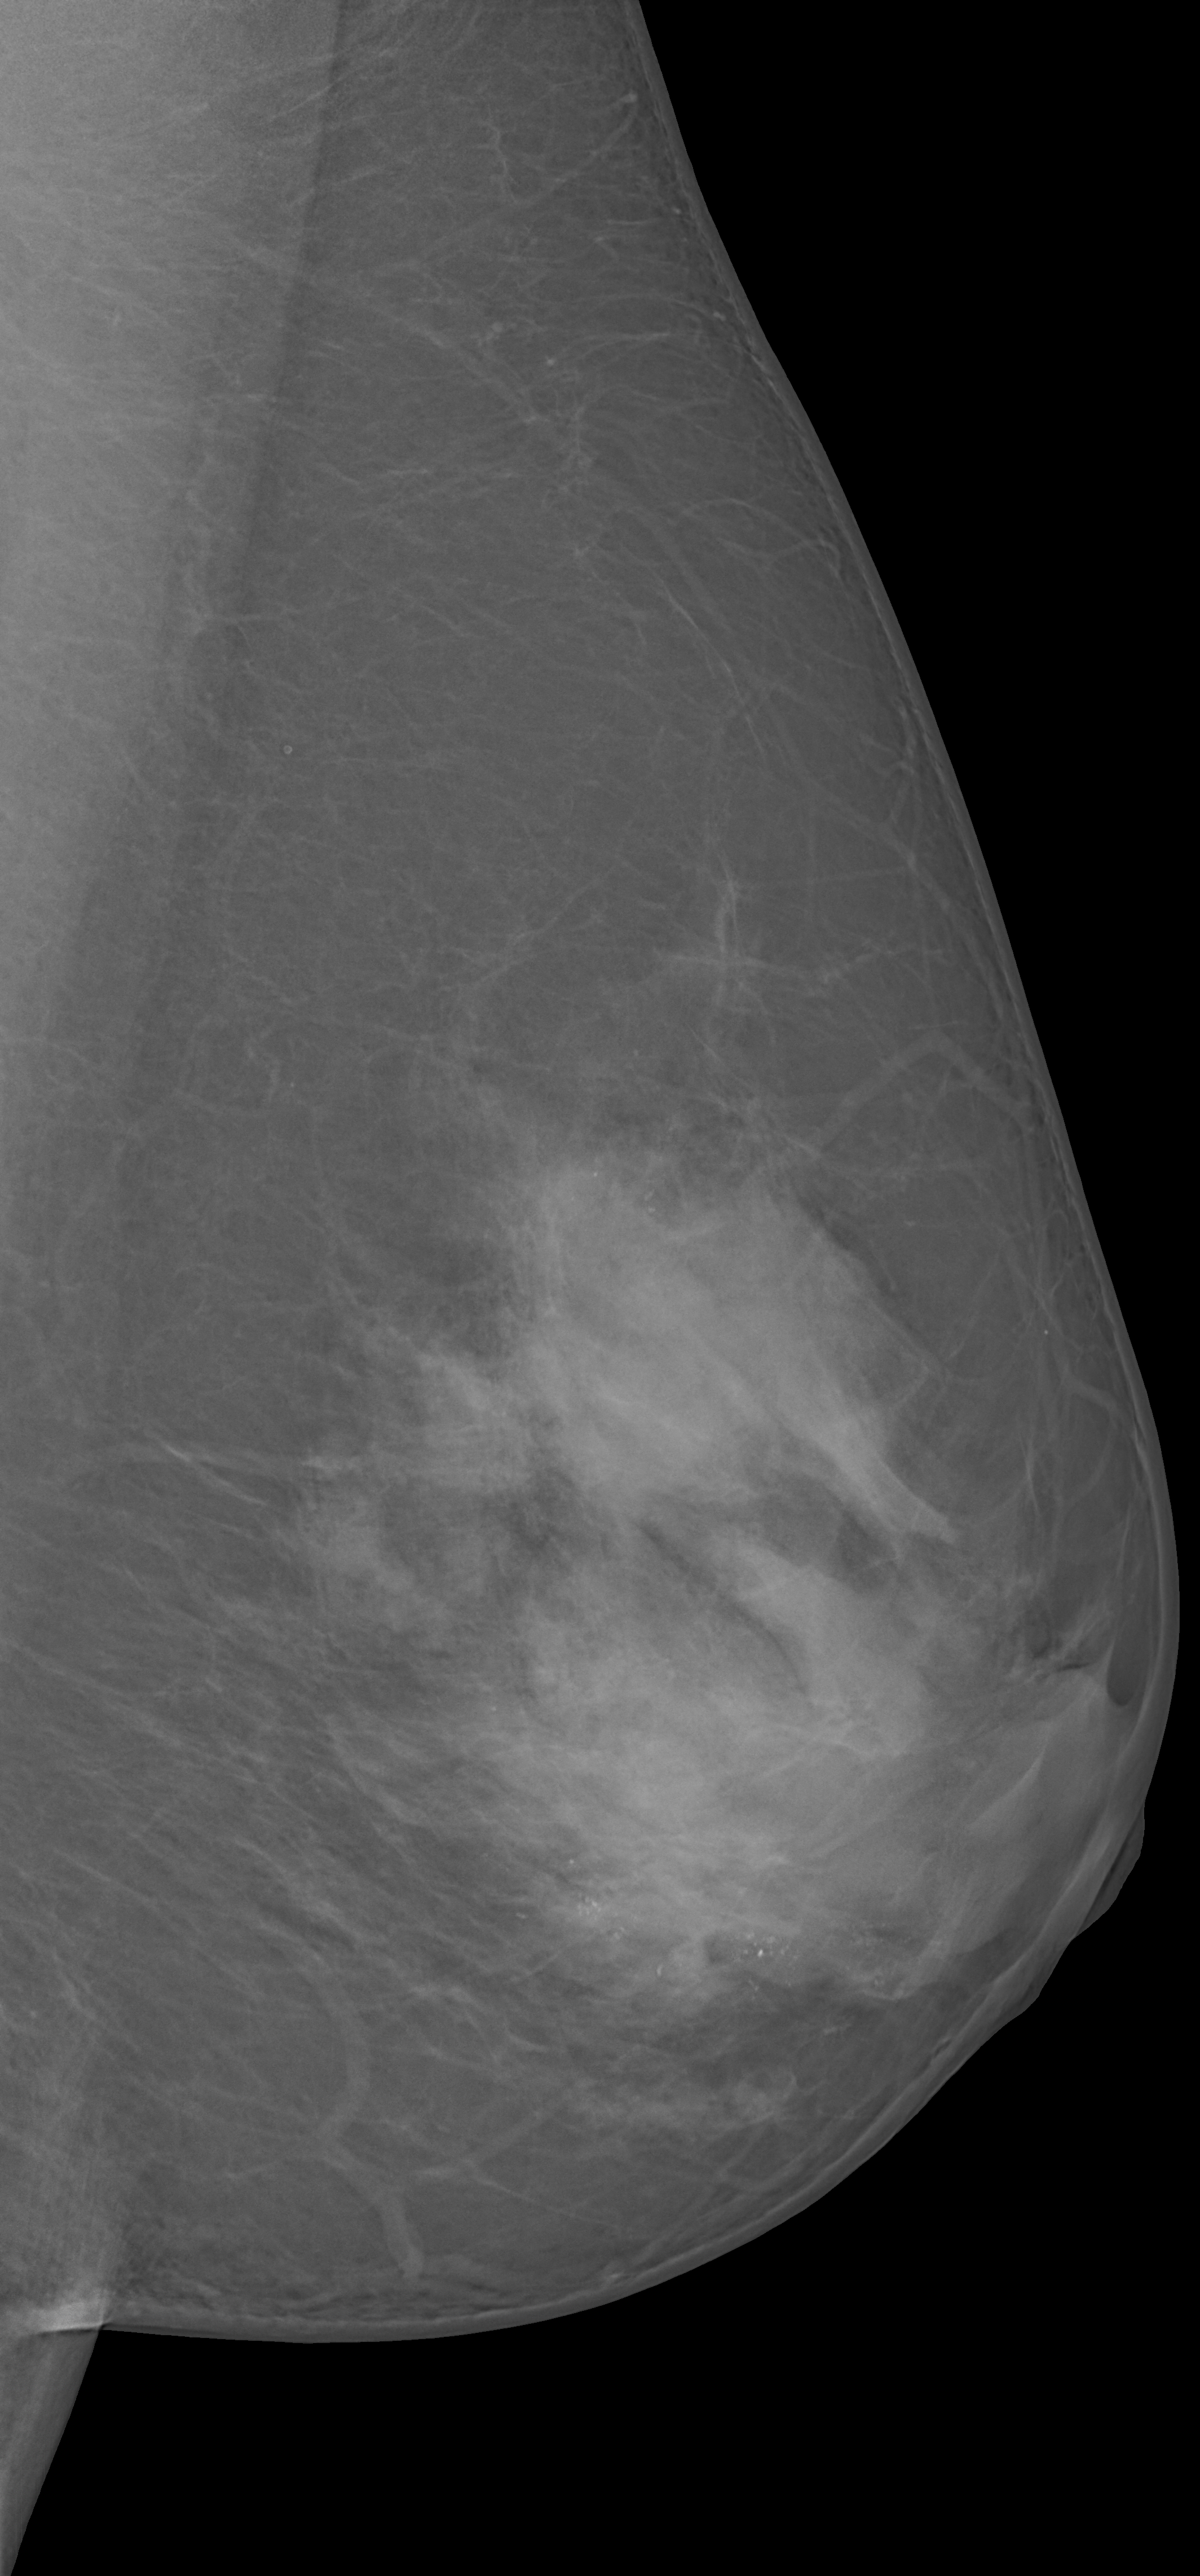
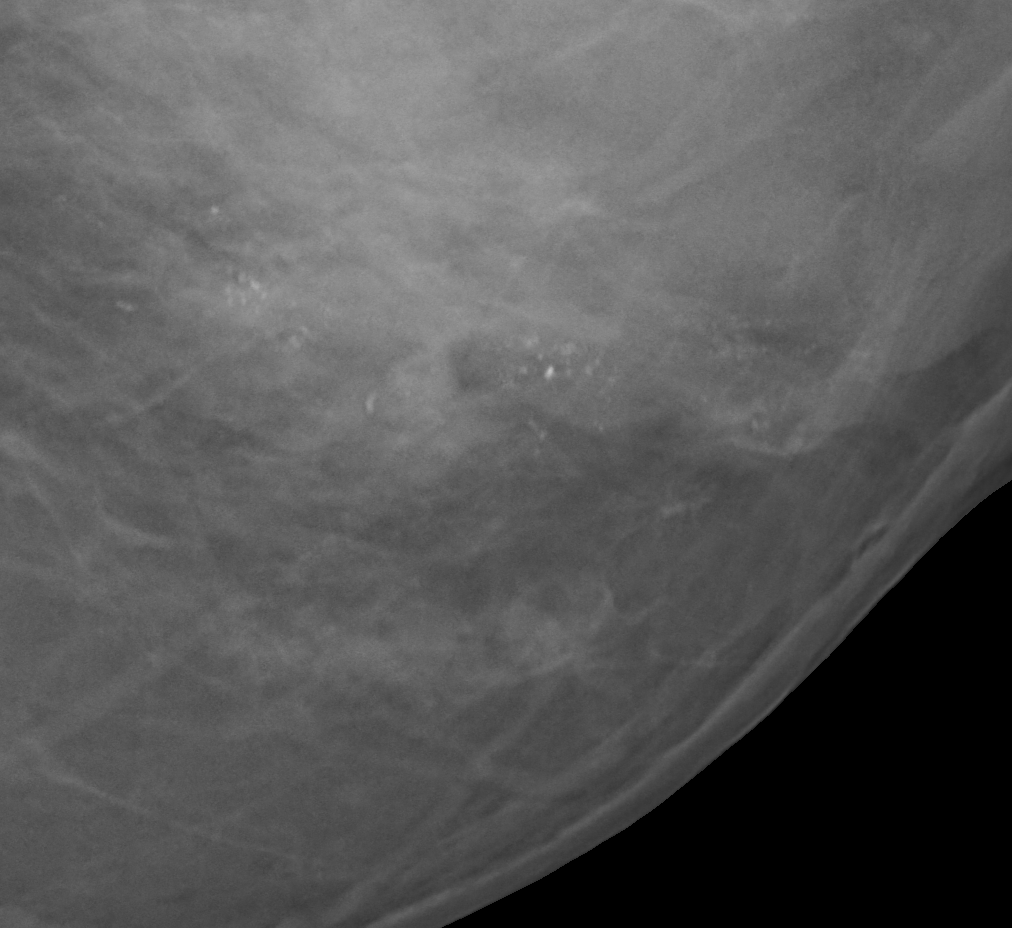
Digital mammography, left breast, mediolateral oblique (MLO) projection.
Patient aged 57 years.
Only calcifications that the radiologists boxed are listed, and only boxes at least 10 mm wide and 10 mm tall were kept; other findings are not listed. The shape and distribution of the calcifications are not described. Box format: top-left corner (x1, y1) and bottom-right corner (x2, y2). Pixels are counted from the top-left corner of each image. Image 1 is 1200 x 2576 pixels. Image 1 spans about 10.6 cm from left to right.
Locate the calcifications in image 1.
Marked in image 1: microcalcifications, at {"x1": 512, "y1": 1811, "x2": 853, "y2": 2045}.
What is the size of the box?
Size of the box: about 30 x 21 mm (width x height).
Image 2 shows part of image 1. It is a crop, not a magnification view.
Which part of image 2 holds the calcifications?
The marked calcifications lie within {"x1": 109, "y1": 121, "x2": 714, "y2": 535} in image 2.